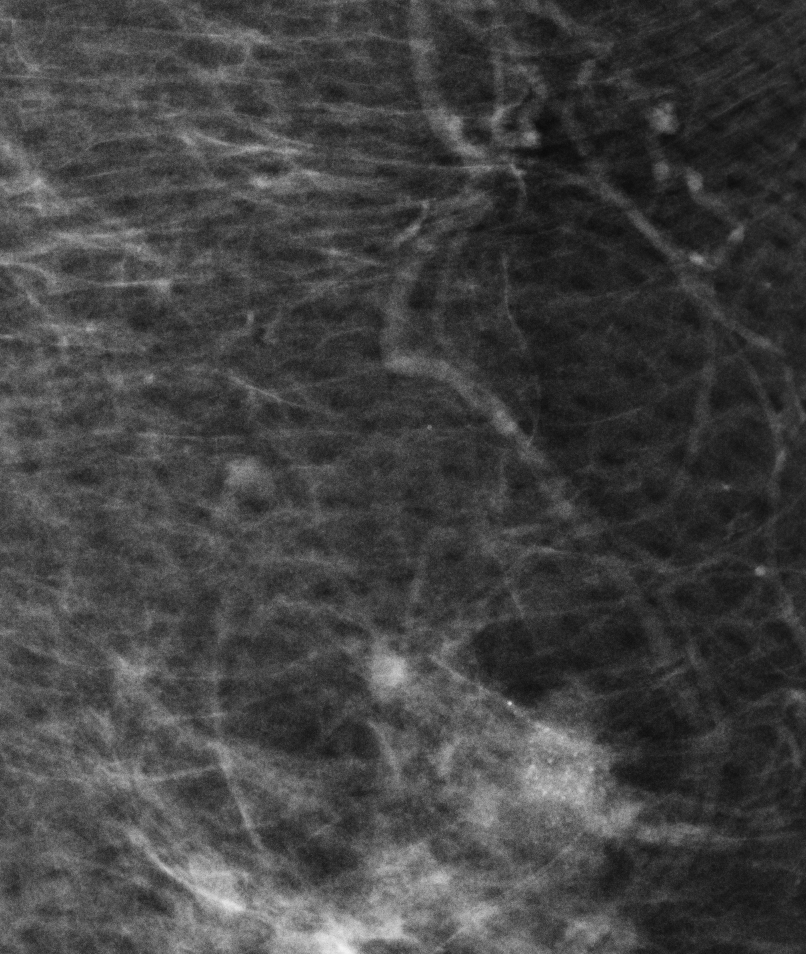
Close-up crop from a mammogram.
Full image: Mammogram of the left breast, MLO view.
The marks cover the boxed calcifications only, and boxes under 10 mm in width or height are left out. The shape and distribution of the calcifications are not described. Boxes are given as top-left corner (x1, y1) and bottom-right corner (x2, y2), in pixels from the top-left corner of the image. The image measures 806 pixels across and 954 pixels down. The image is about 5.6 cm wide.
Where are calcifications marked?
Calcifications are marked (one box): (x1=479, y1=662, x2=655, y2=858).
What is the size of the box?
The box measures about 12 x 14 mm (width x height).